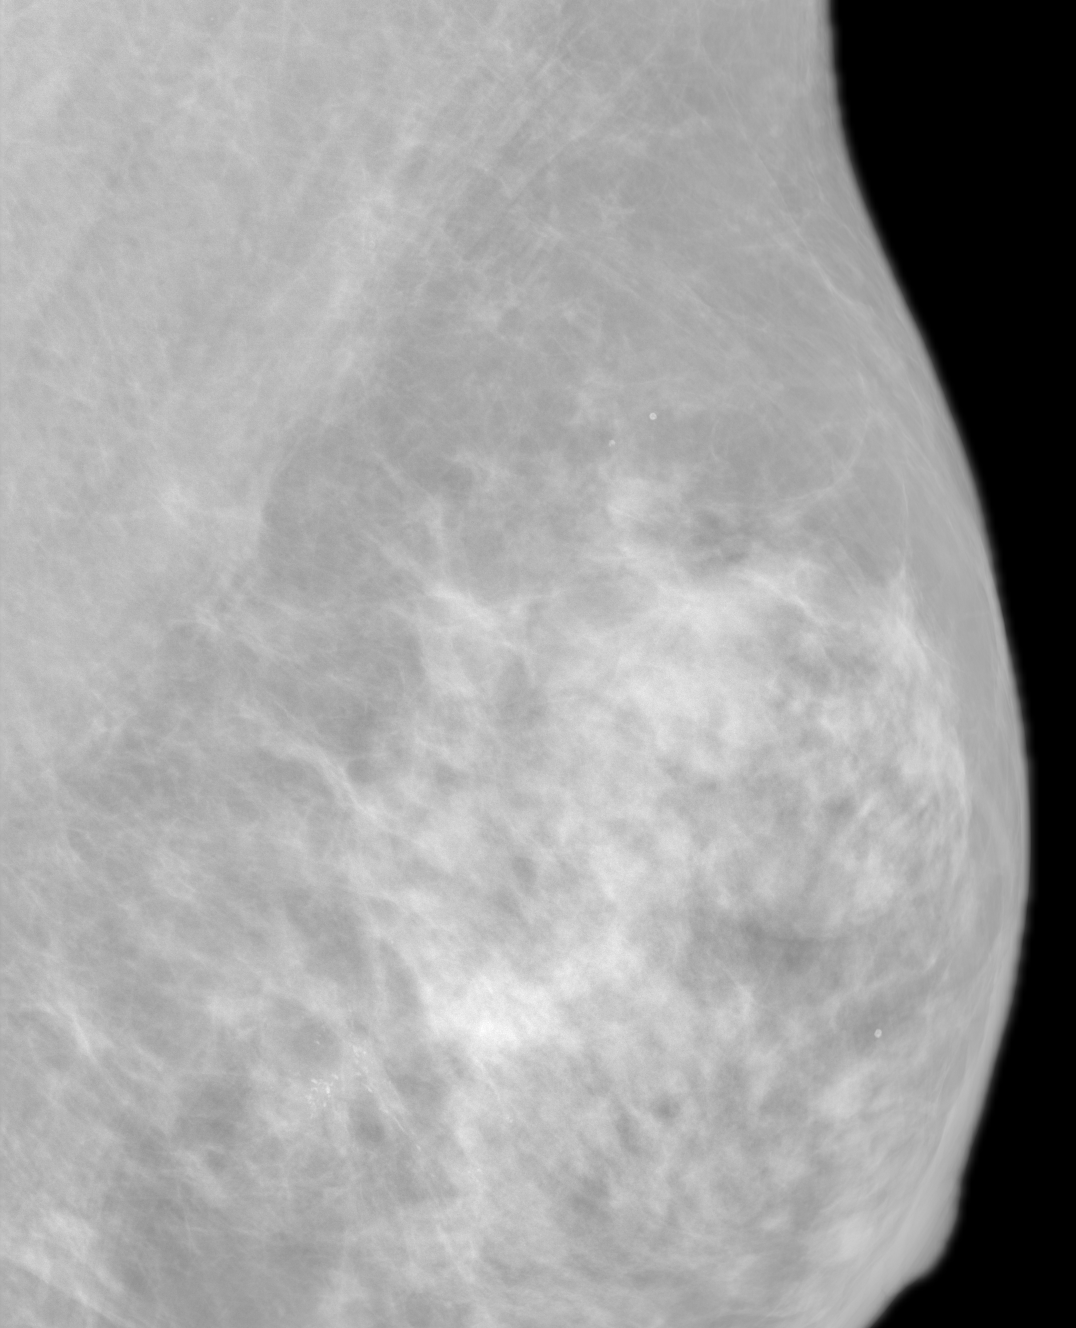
This image is cropped from a mammogram.
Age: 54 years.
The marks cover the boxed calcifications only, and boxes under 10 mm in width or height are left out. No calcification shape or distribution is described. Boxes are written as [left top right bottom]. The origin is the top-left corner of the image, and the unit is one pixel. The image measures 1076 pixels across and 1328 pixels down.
Marked microcalcifications: [288 916 687 1137]